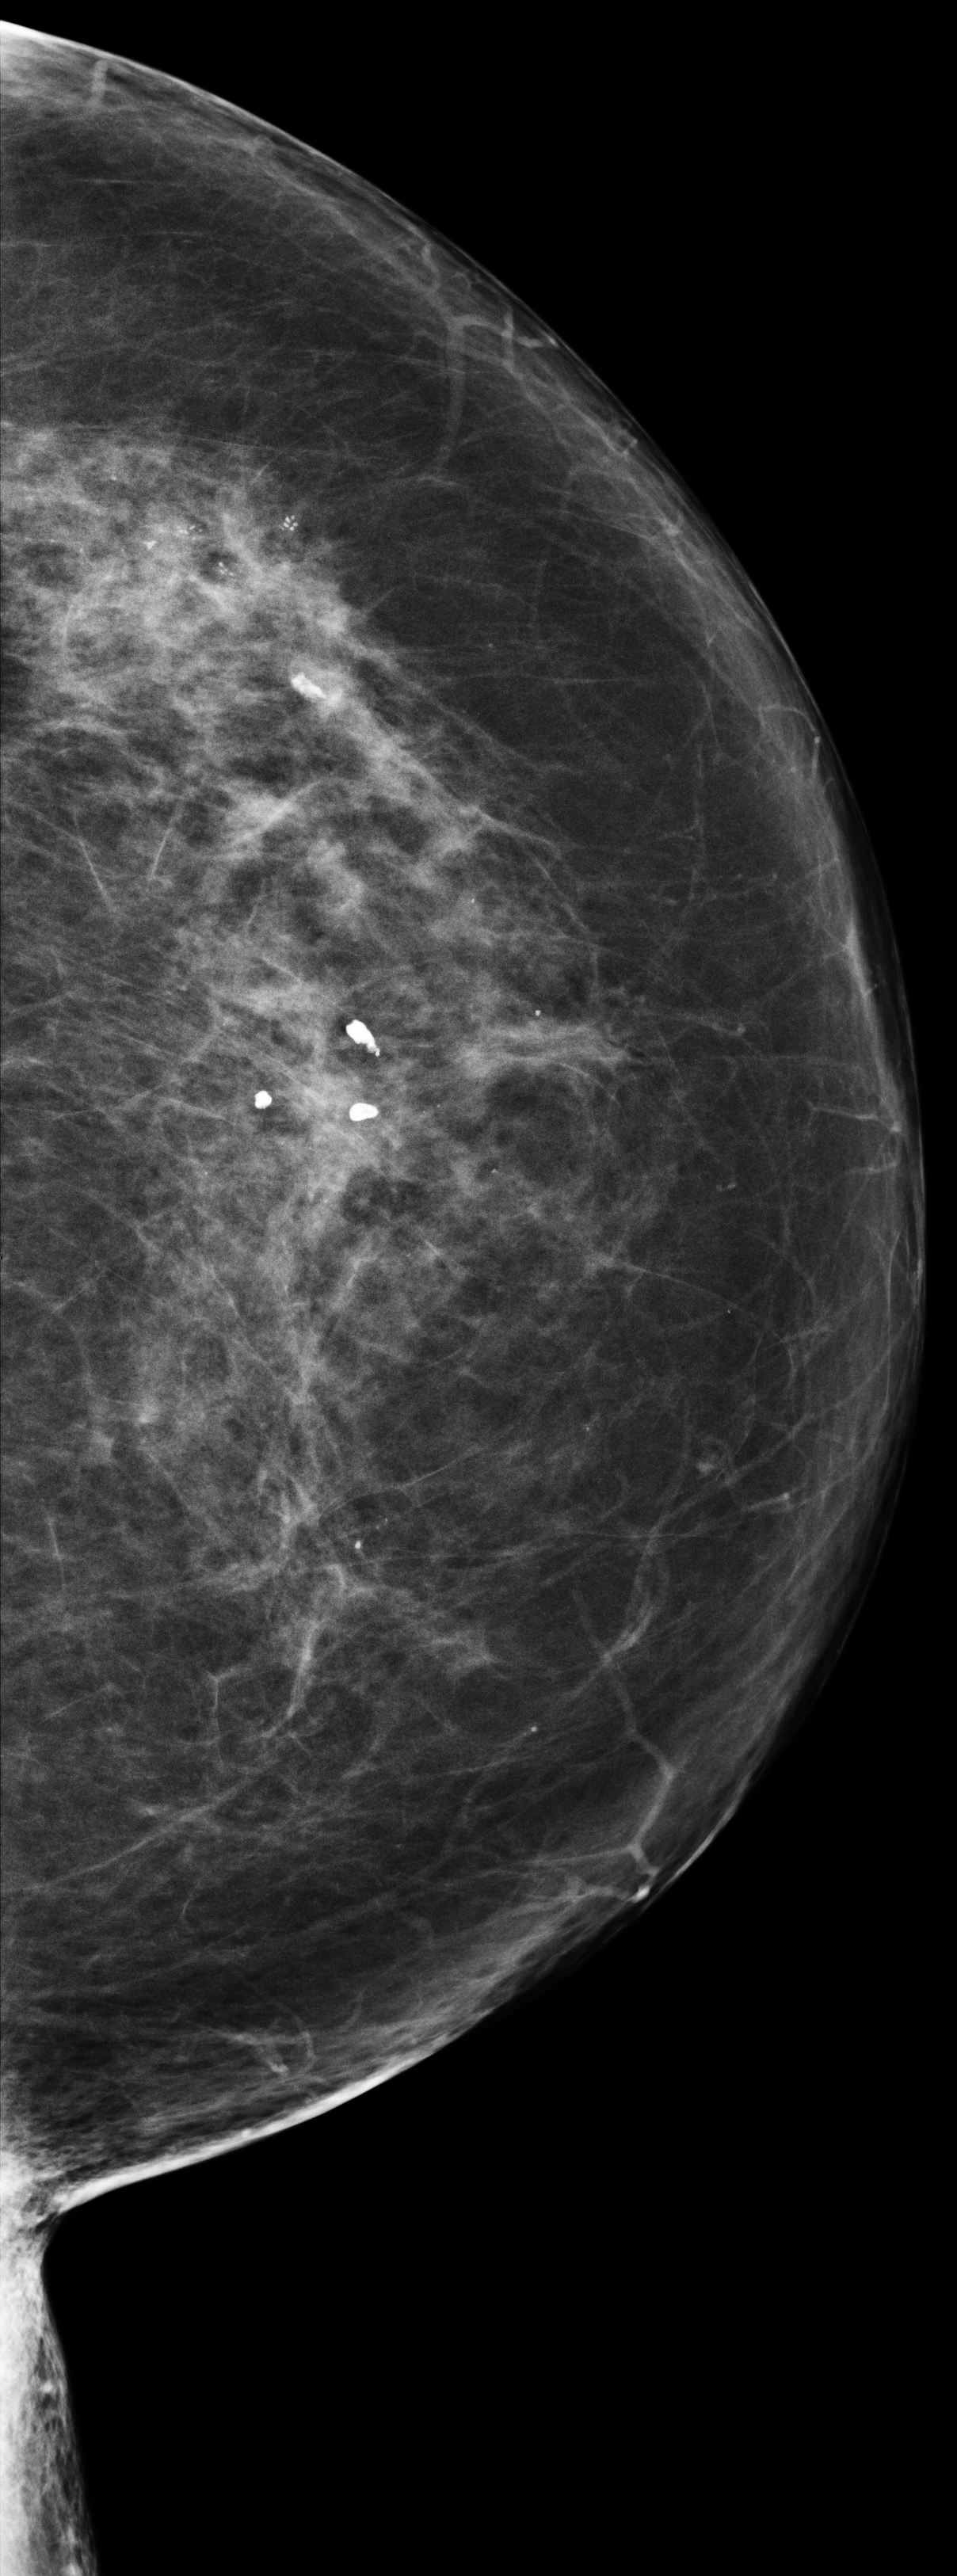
Examination: mammography. Left breast, craniocaudal view.
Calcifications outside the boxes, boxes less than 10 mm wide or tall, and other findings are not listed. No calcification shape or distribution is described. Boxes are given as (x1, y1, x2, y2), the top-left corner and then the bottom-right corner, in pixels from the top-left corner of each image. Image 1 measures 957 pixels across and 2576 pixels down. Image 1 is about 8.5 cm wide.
The radiologists marked microcalcifications in image 1: (39, 387, 316, 664).
Size of the box: about 25 x 25 mm (width x height).
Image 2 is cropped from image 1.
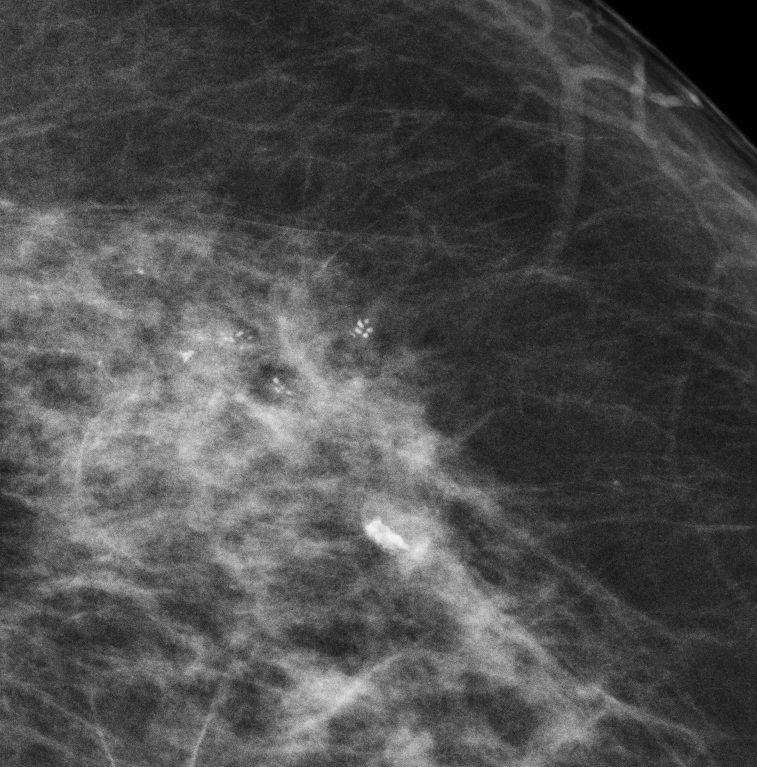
In image 2, the box around the marked calcifications lies at (46, 156, 396, 506).